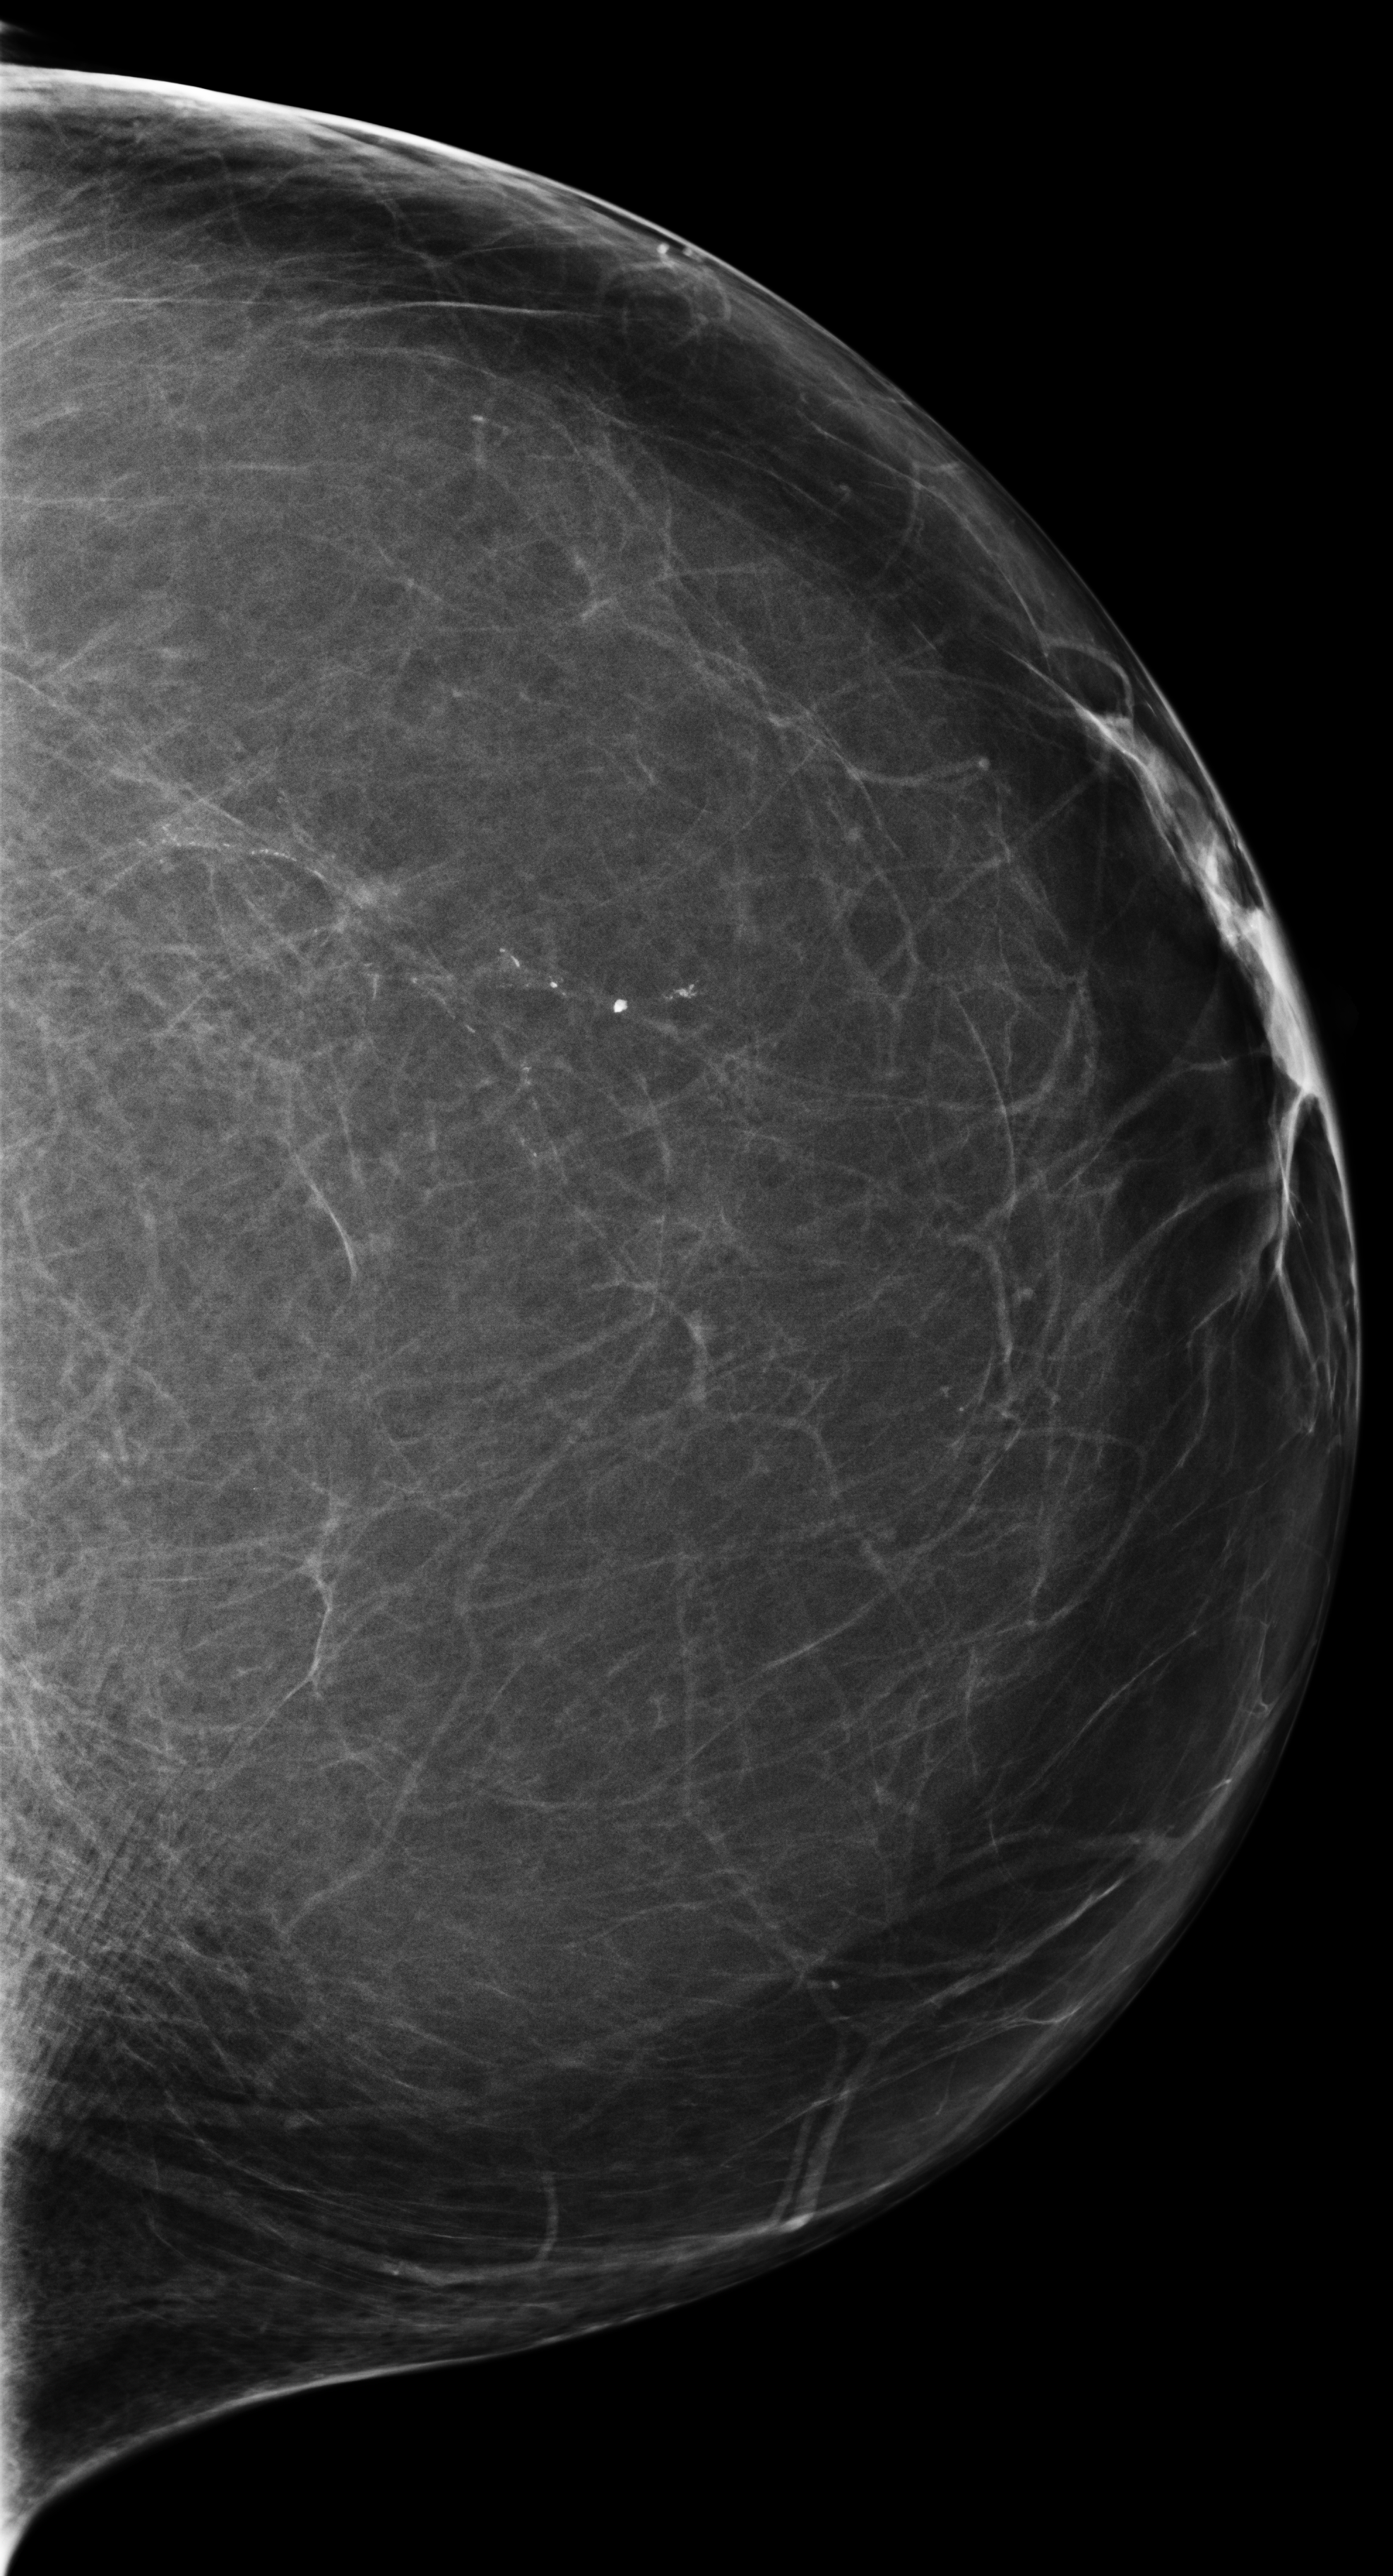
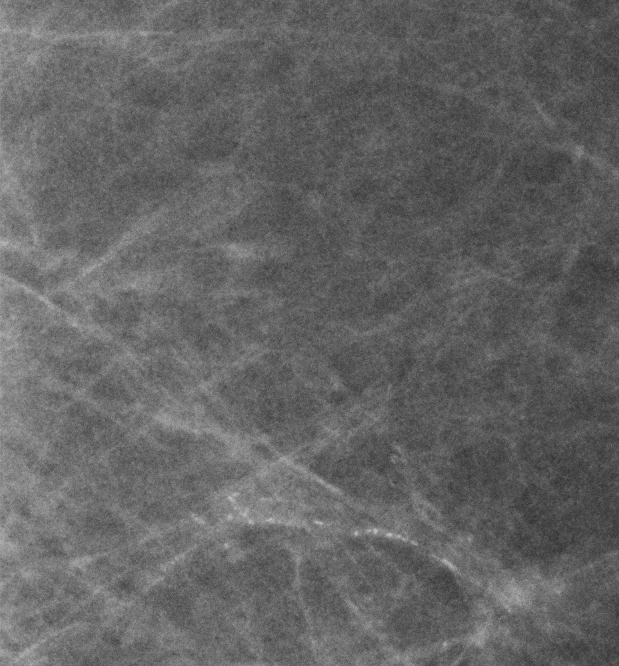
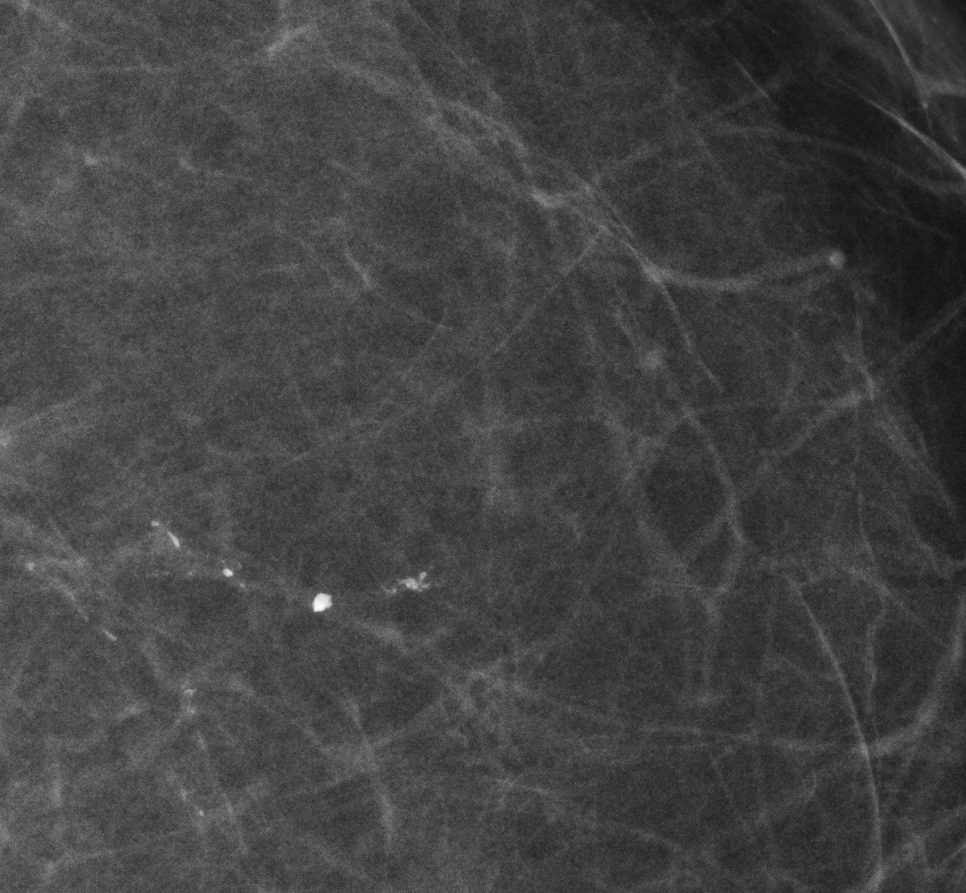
Digital mammography, left breast, craniocaudal projection.
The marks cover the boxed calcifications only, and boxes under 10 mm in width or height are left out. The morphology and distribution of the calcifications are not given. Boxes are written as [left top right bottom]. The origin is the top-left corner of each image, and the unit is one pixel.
Calcifications are marked in image 1 (two boxes): [126 799 369 920] and [450 935 730 1140].
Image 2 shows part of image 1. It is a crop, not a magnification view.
Marked in image 2: calcifications, at [176 458 520 629].
Image 2 contains the first of the boxes listed for image 1.
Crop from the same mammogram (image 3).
In image 3, the box around the marked calcifications lies at [81 502 477 792].
Image 3 contains the second of the boxes listed for image 1.